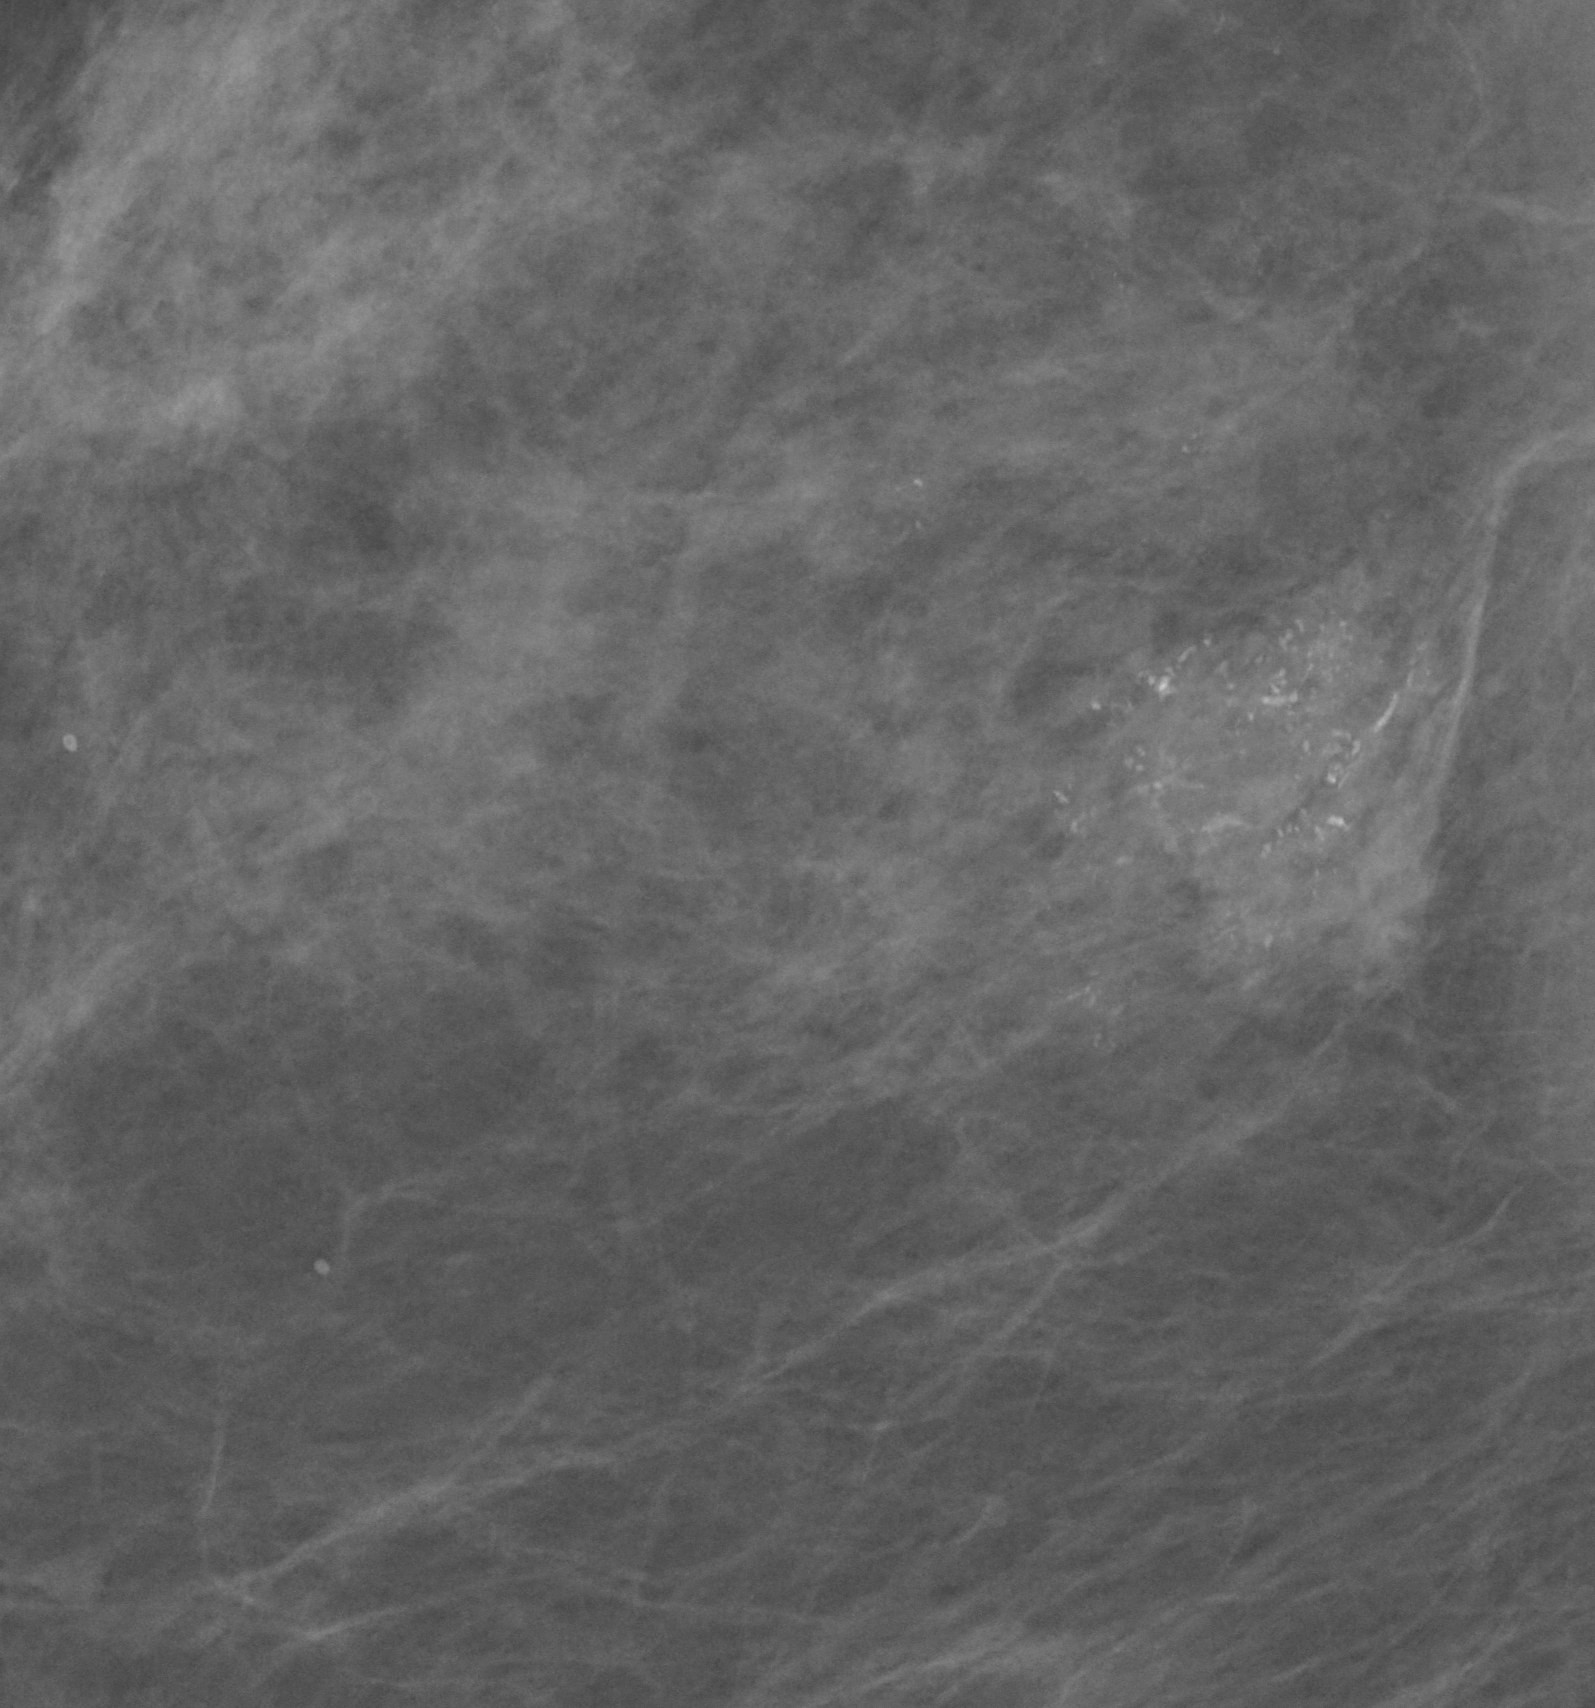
Close-up crop from a mammogram.
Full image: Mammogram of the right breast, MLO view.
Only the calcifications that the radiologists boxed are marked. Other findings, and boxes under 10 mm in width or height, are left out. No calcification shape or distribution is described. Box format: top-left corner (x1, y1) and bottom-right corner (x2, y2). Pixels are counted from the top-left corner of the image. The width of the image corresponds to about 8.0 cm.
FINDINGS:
The radiologists marked microcalcifications: {"x1": 996, "y1": 536, "x2": 1484, "y2": 1000}.
The box measures about 24 x 23 mm (width x height).